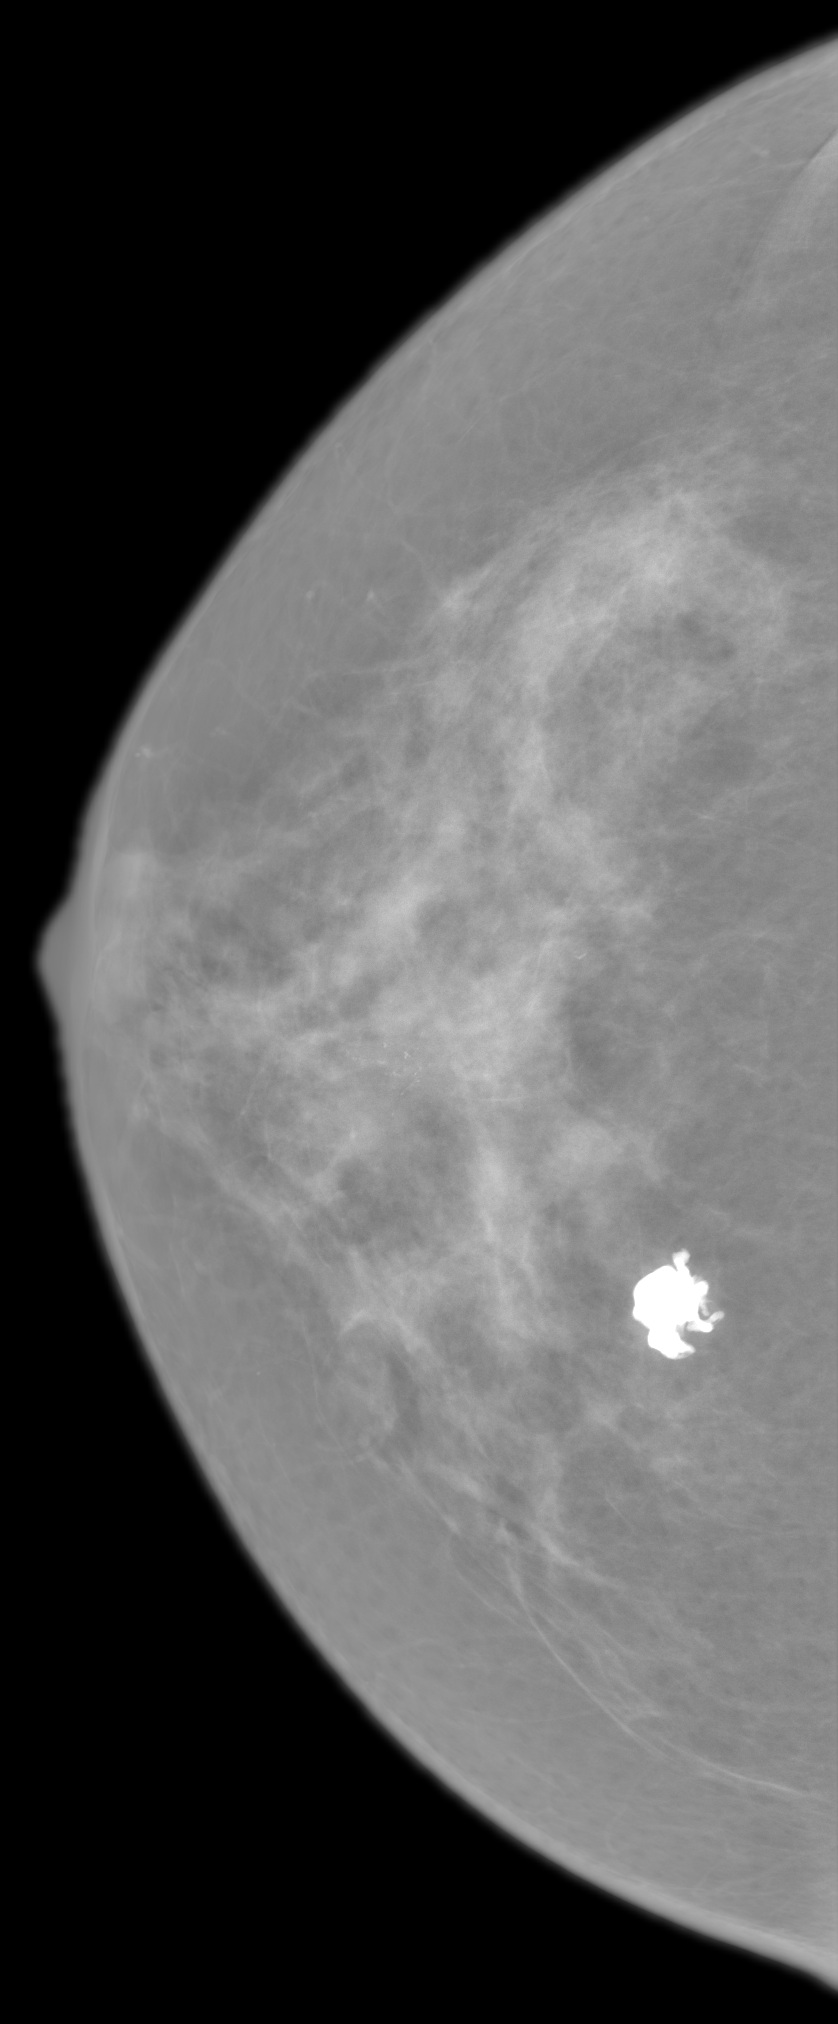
Digital mammography, right breast, CC projection.
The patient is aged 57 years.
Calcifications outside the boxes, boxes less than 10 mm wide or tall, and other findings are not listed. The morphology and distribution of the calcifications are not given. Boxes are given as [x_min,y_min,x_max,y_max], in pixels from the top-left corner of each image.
{"image": 1, "finding": "calcifications", "boxes": [[340,949,594,1122]]}
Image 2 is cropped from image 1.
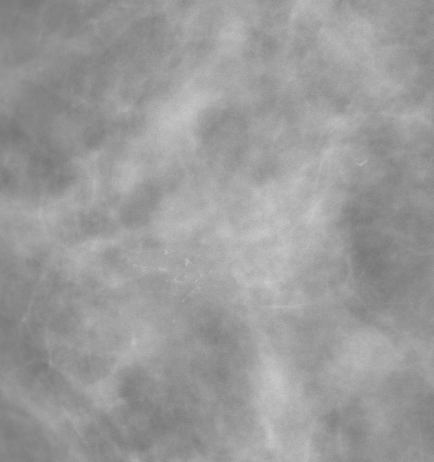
{"image": 2, "finding": "calcifications", "boxes": [[121,156,375,329]]}